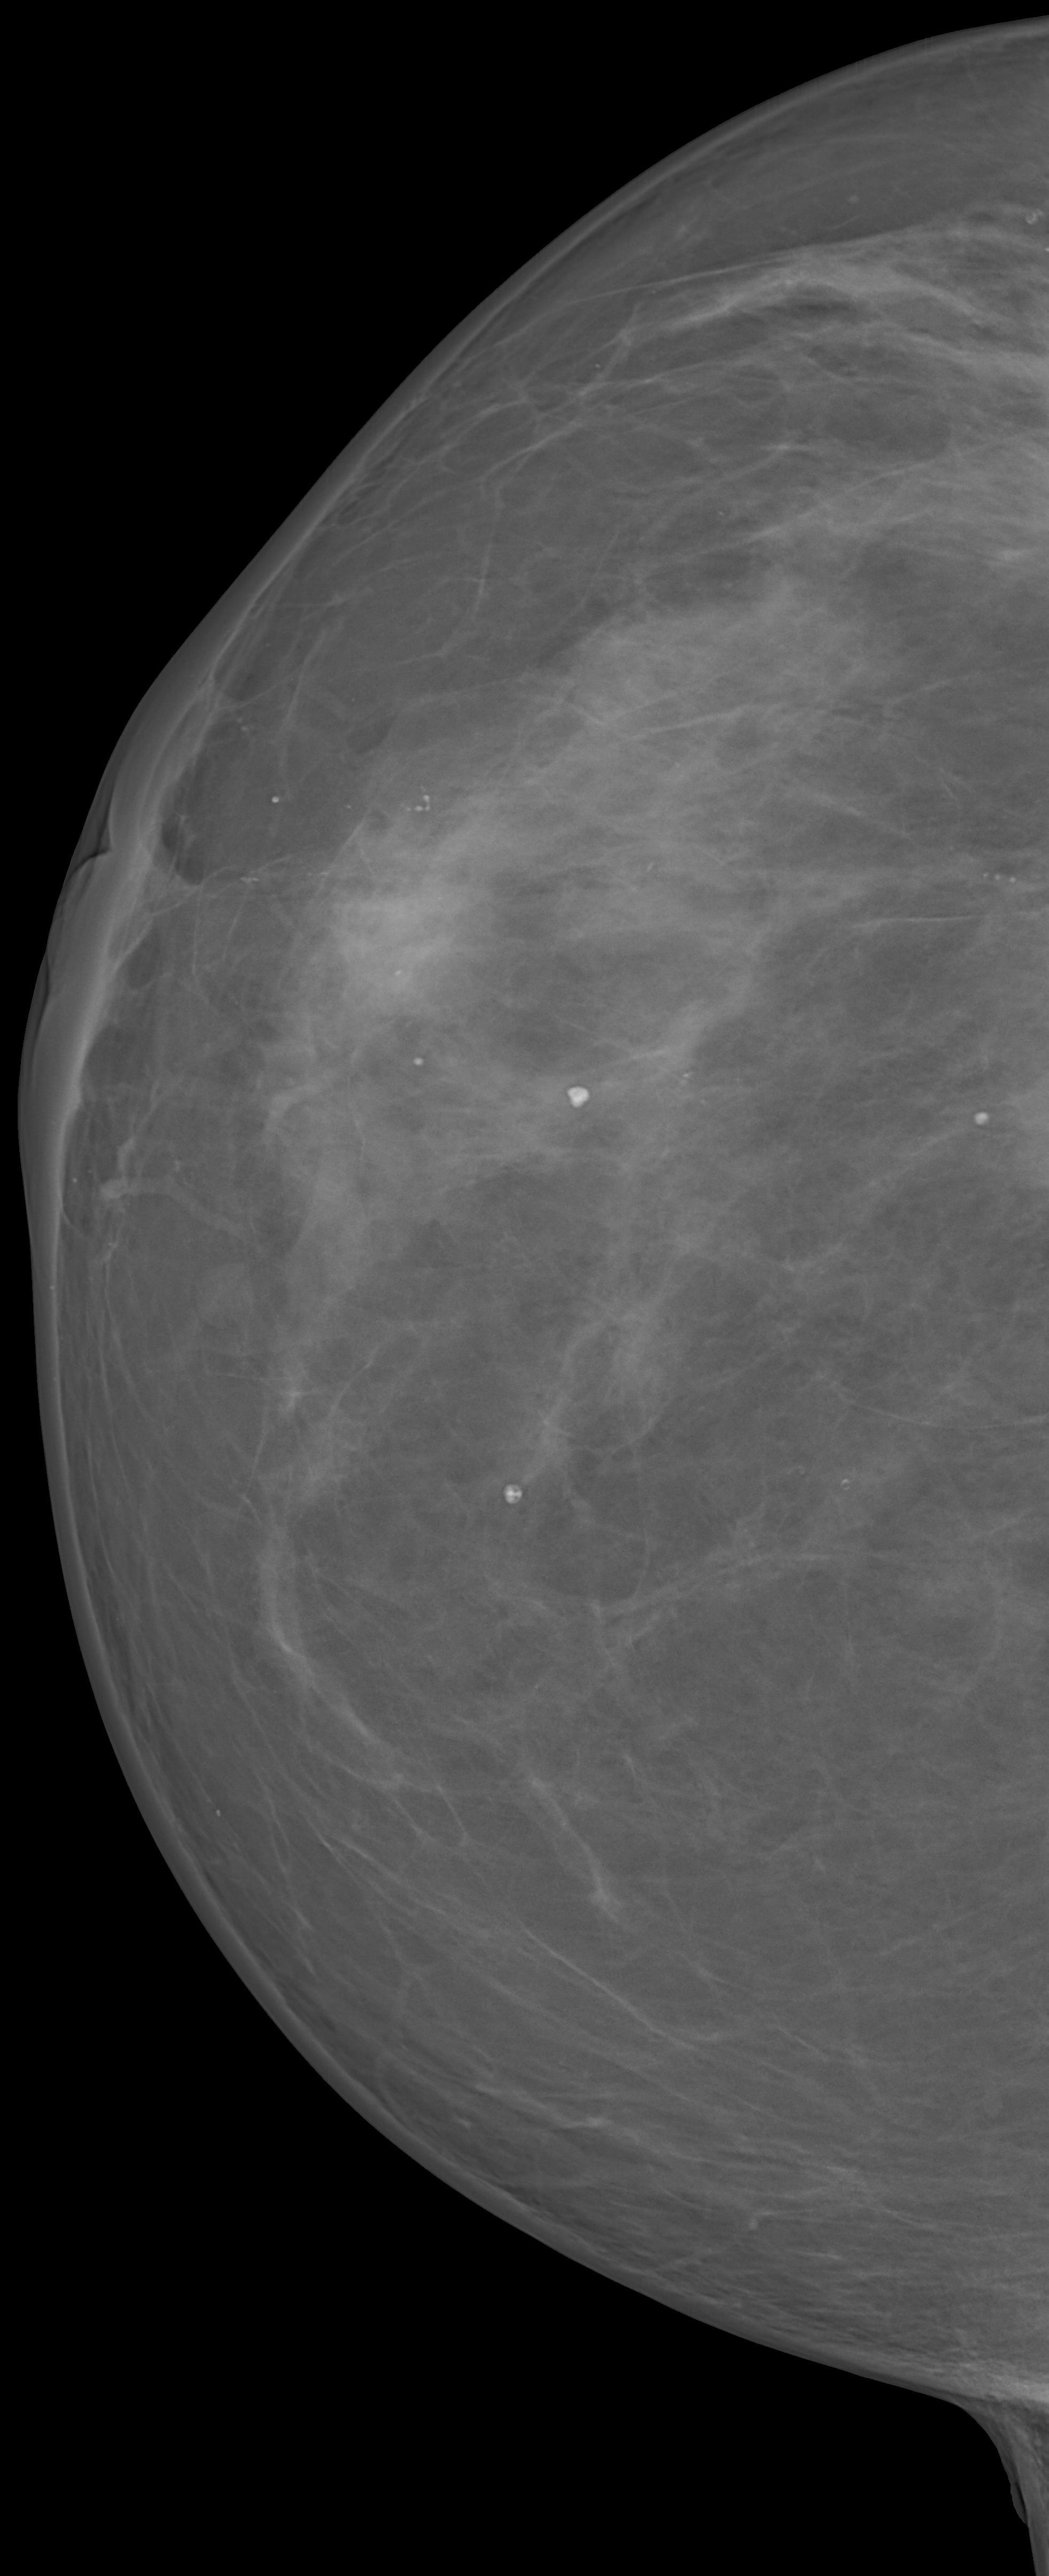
Craniocaudal view, right breast, digital mammogram.
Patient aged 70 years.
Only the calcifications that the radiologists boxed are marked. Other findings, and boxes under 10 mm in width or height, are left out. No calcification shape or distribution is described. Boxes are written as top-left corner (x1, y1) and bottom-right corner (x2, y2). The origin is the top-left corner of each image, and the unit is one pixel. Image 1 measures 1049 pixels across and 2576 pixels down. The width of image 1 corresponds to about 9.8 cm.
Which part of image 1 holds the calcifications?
In image 1, one box marks microcalcifications, at {"x1": 924, "y1": 772, "x2": 1049, "y2": 975}.
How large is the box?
Size of the box: about 12 x 19 mm (width x height).
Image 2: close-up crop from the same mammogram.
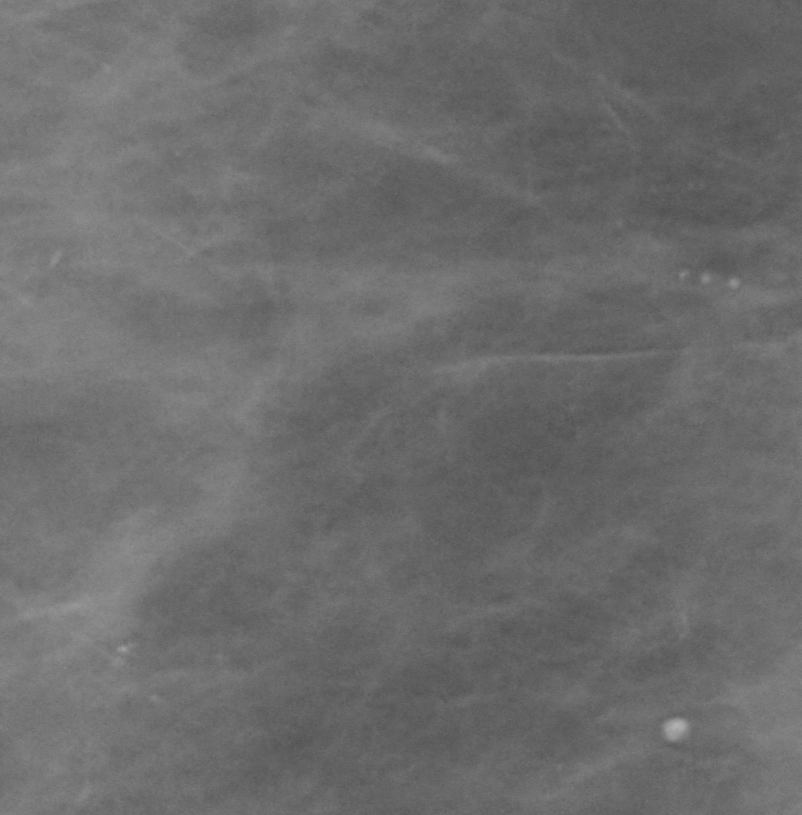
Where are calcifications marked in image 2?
In image 2, the box around the marked calcifications lies at {"x1": 569, "y1": 82, "x2": 802, "y2": 461}.